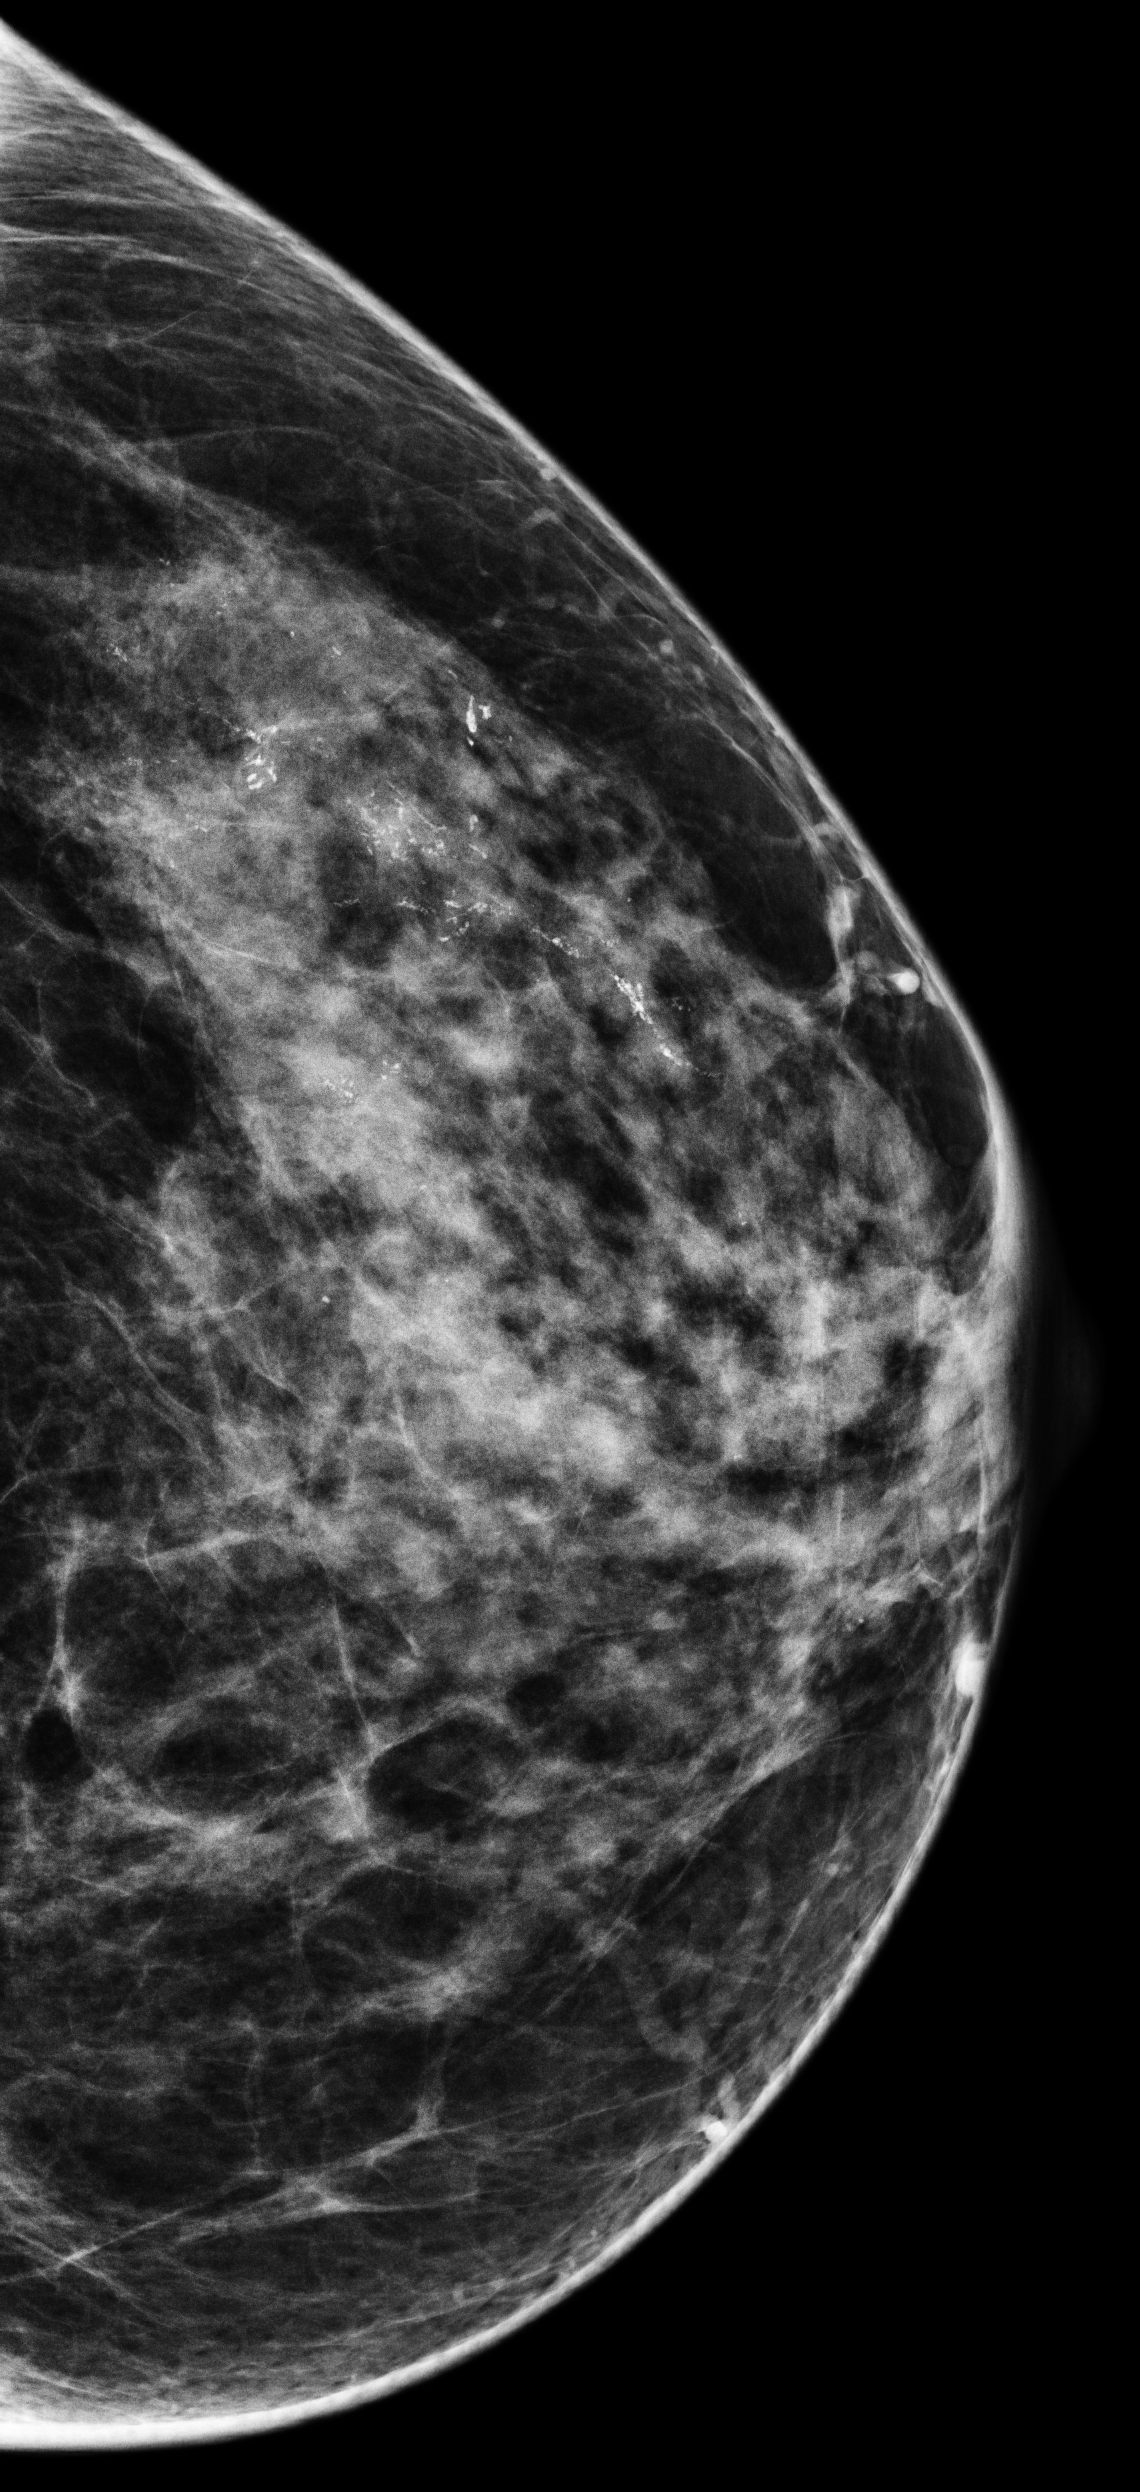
Craniocaudal view, left breast, digital mammogram.
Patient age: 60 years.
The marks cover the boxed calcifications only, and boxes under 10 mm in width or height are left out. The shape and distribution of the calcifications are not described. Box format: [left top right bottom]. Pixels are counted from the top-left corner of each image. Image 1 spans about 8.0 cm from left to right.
Microcalcifications are marked in image 1 (two boxes): [156 677 355 829] and [516 900 744 1083].
Size of the boxes: about 14 x 11 mm and 16 x 13 mm (width x height).
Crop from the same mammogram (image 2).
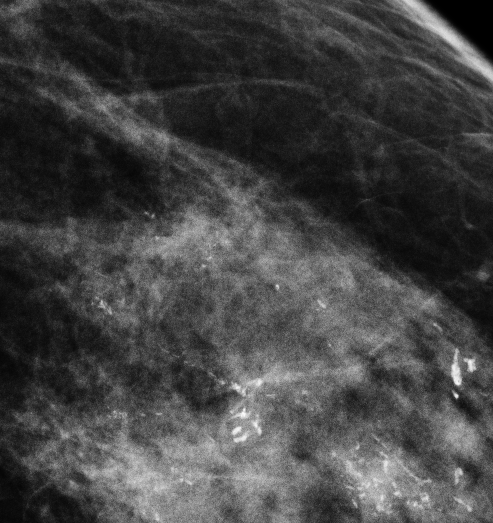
The marked calcifications lie within [141 330 340 482] in image 2.
Image 2 contains the first of the boxes listed for image 1.
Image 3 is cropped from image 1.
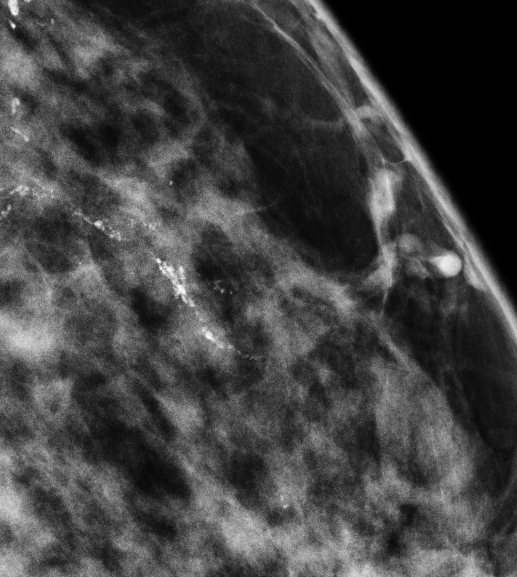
Within this crop (image 3) the box around the marked calcifications lies at [58 183 286 366].
Image 3 contains the second of the boxes listed for image 1.